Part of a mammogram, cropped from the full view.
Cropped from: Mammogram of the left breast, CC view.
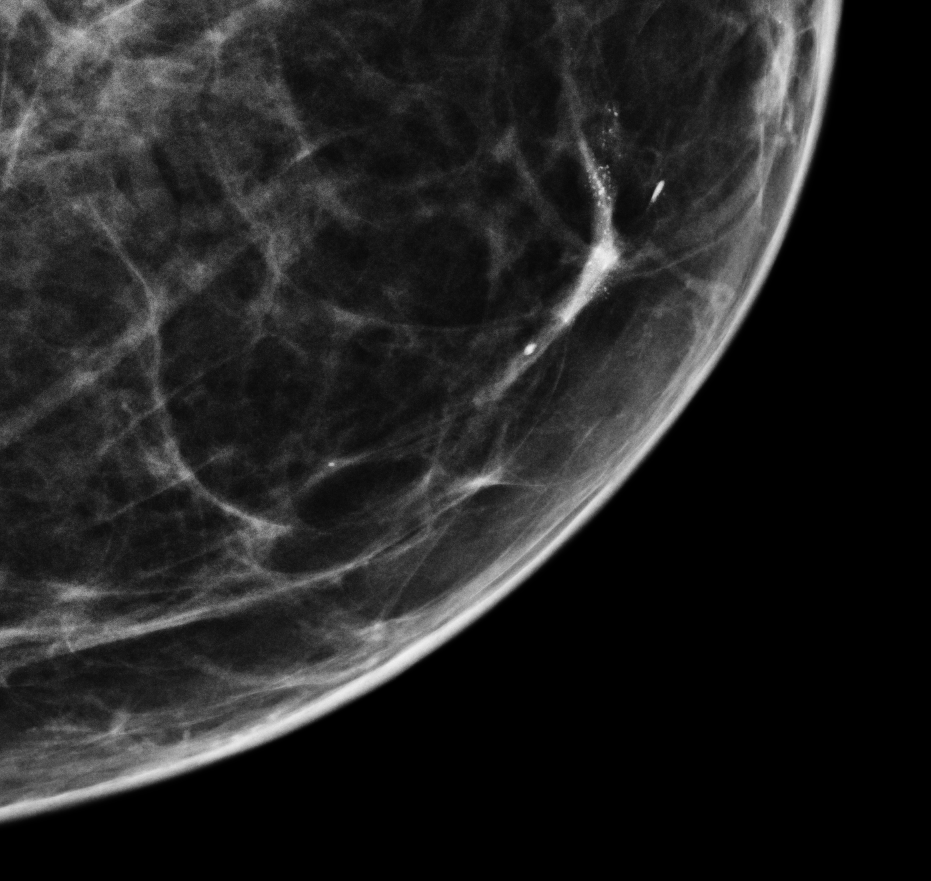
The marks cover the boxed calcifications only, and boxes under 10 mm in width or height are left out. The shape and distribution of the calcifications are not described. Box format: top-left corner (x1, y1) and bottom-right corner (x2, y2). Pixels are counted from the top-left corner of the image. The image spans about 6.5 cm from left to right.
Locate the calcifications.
Calcifications are marked (one box): (x1=524, y1=70, x2=705, y2=309).
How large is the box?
Size of the box: about 13 x 17 mm (width x height).